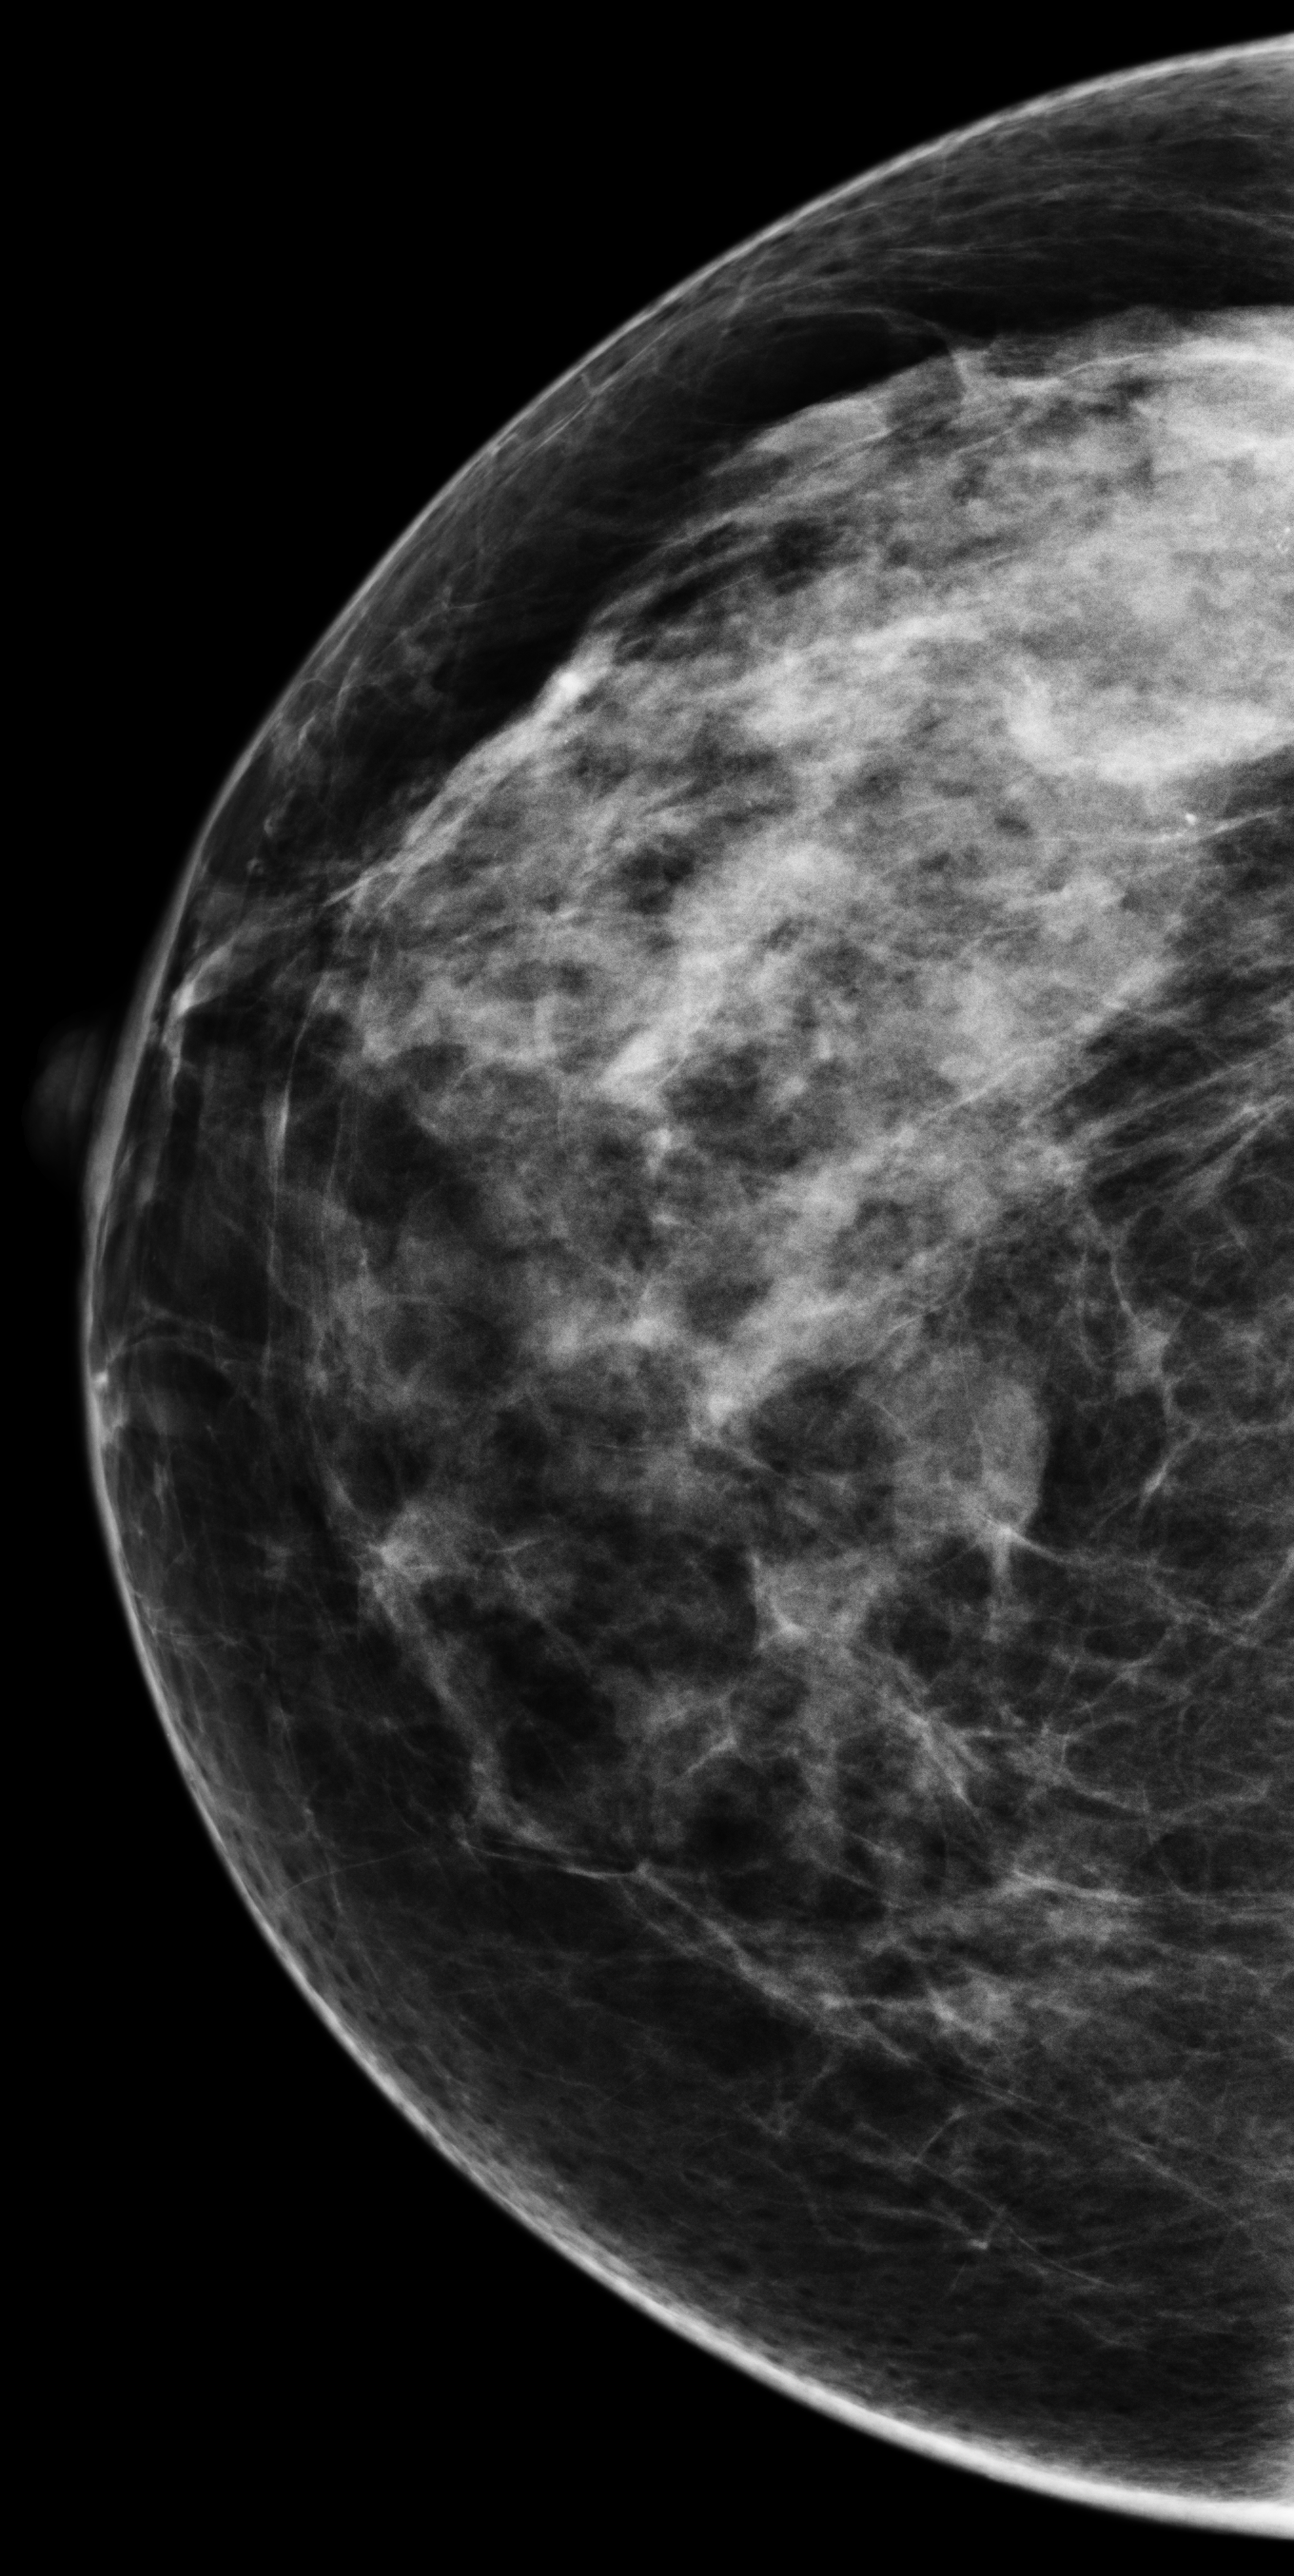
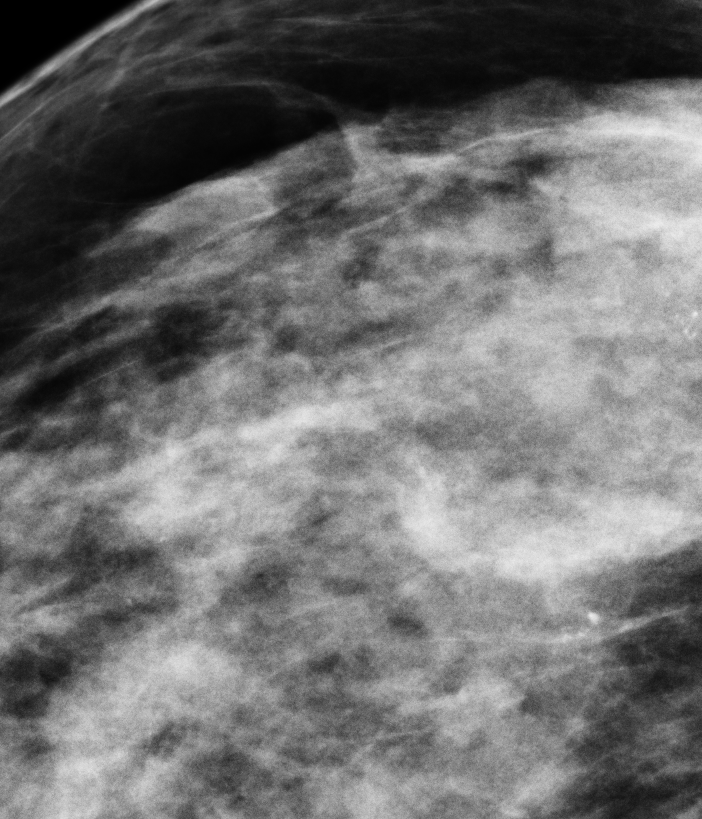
Mammogram of the right breast, craniocaudal (CC) view.
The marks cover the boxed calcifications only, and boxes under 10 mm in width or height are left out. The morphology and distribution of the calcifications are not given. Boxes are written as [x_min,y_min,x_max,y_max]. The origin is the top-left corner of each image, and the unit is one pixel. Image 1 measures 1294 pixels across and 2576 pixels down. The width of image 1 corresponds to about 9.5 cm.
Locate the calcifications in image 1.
The radiologists marked microcalcifications in image 1: [1130,479,1294,917].
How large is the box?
The box measures about 12 x 32 mm (width x height).
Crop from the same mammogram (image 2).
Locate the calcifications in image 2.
The radiologists marked microcalcifications in image 2: [530,261,702,721].